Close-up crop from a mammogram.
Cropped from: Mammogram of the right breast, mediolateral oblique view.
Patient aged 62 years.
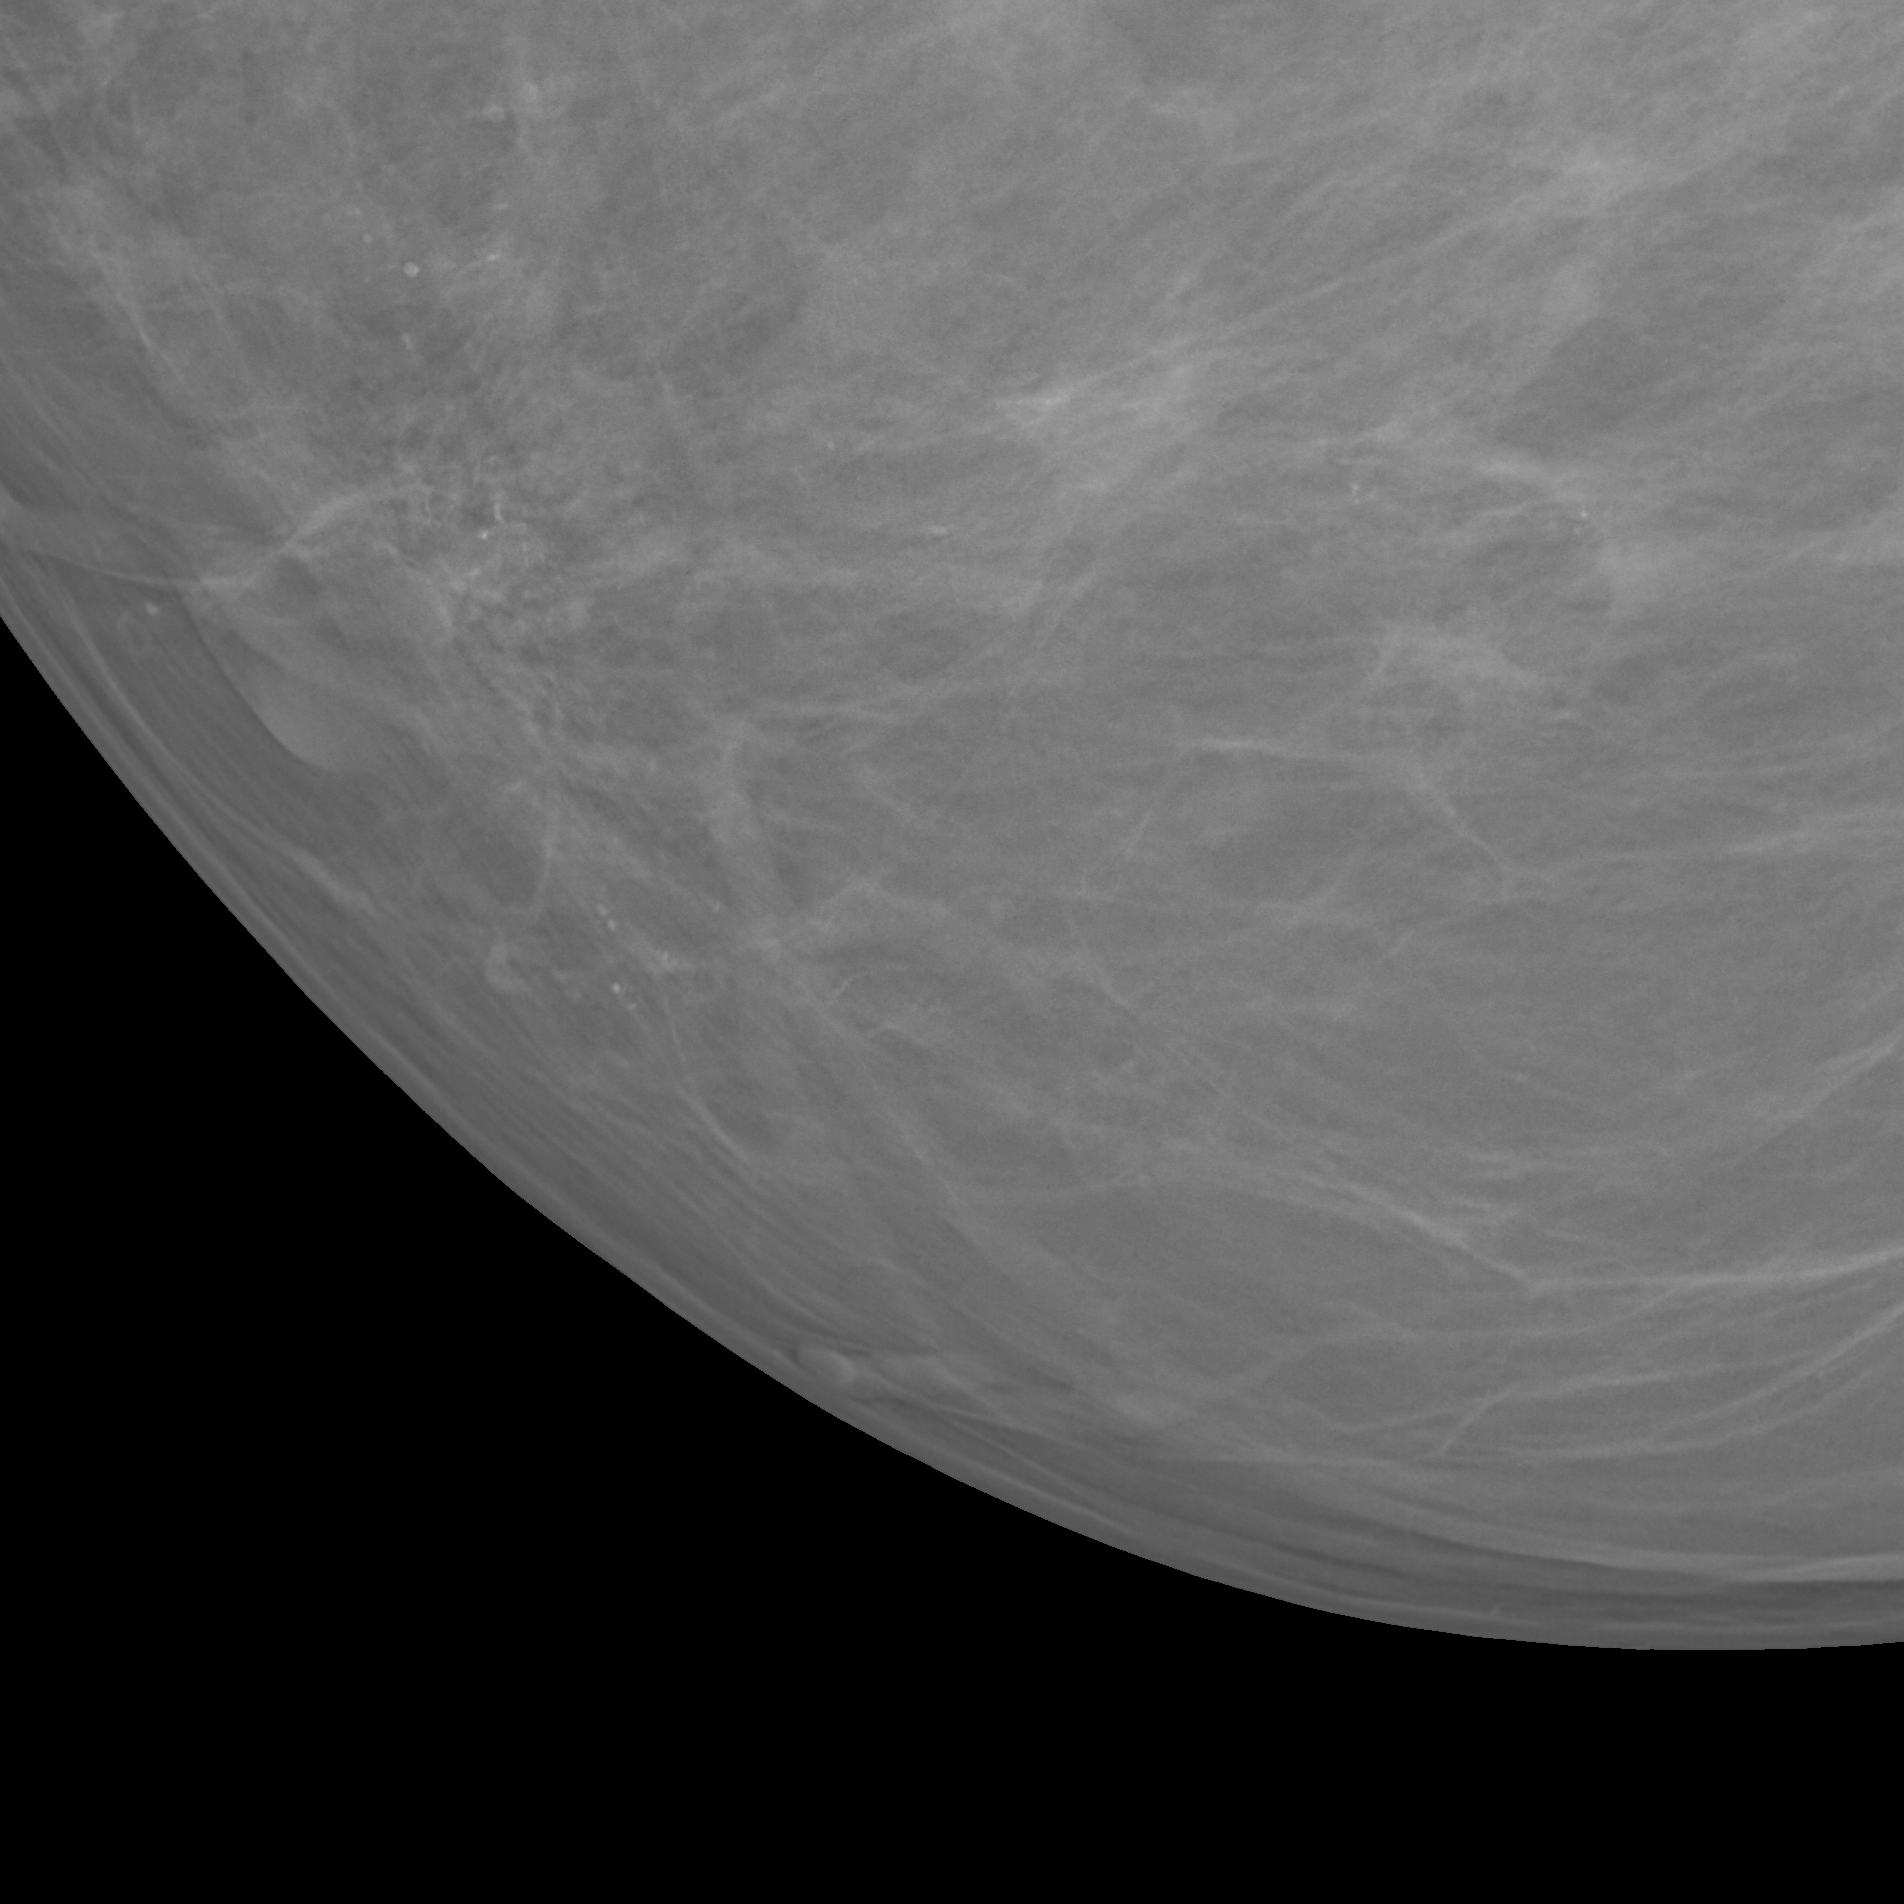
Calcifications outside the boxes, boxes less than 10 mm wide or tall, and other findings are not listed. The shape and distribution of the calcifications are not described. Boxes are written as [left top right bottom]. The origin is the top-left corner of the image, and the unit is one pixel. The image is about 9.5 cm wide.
The radiologists marked microcalcifications: [263 164 680 1014].
The box measures about 21 x 42 mm (width x height).